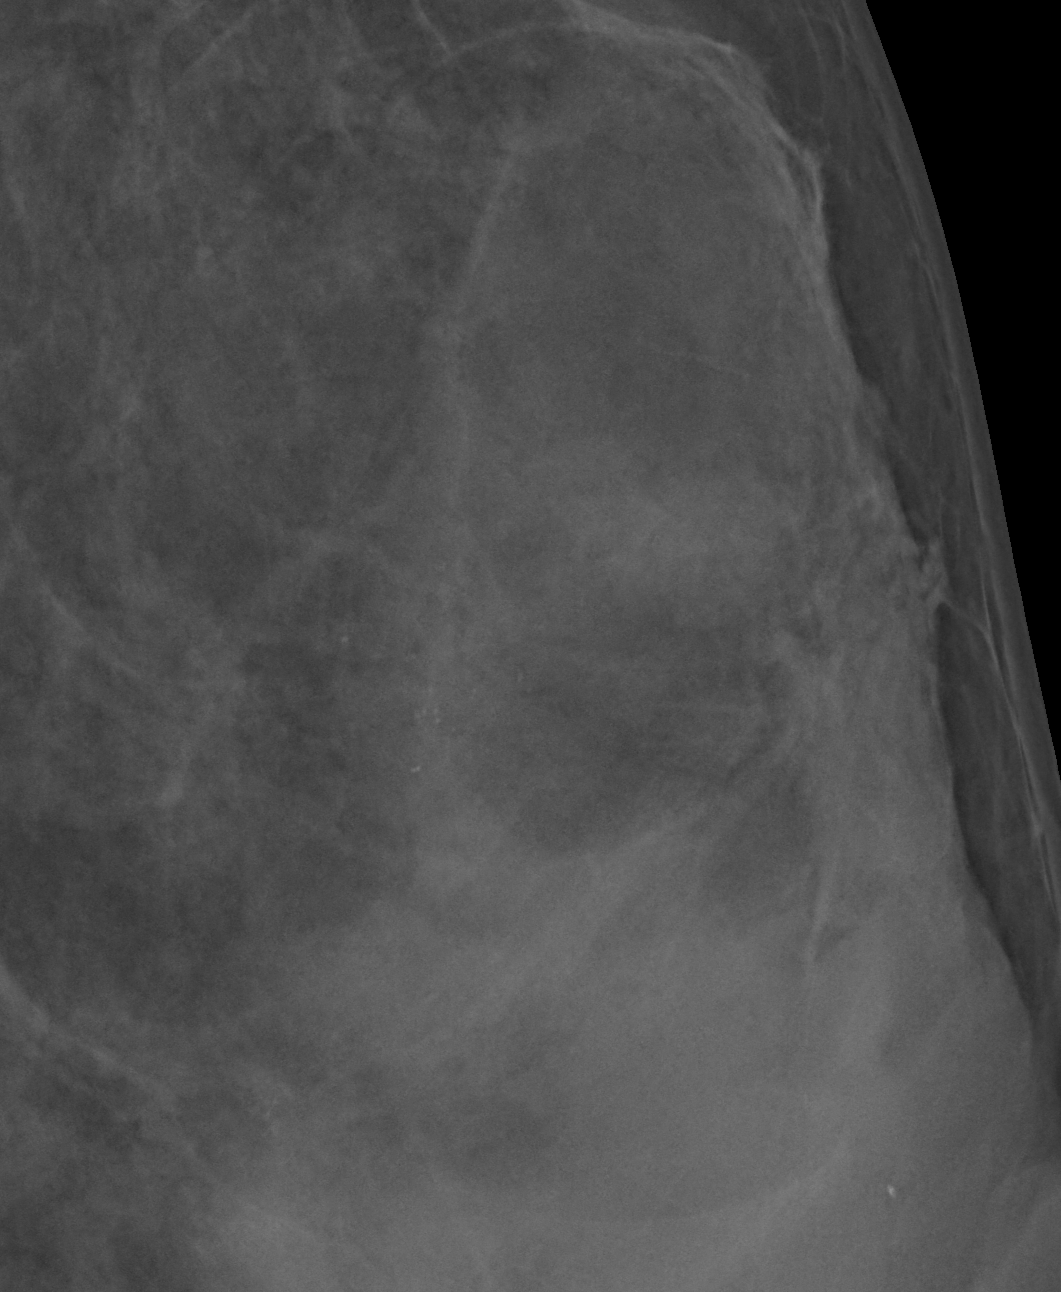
Close-up crop from a mammogram.
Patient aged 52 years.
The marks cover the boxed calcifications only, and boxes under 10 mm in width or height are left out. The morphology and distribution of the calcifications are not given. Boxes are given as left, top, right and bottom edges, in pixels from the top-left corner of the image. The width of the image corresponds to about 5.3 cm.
{"finding": "microcalcifications", "boxes": [{"left": 323, "top": 575, "right": 544, "bottom": 859}], "box_sizes": ["11 x 14 mm"]}